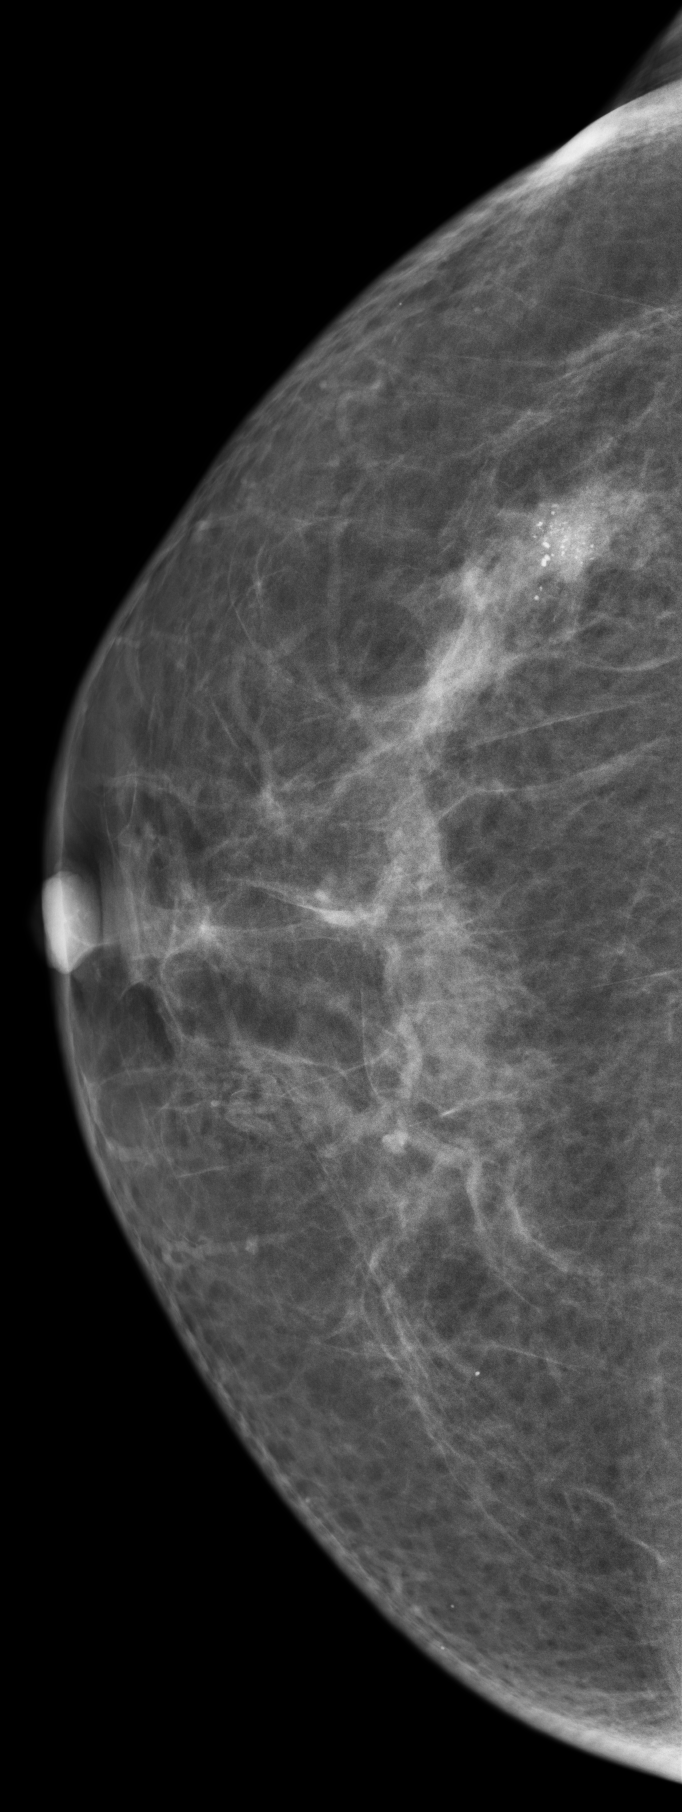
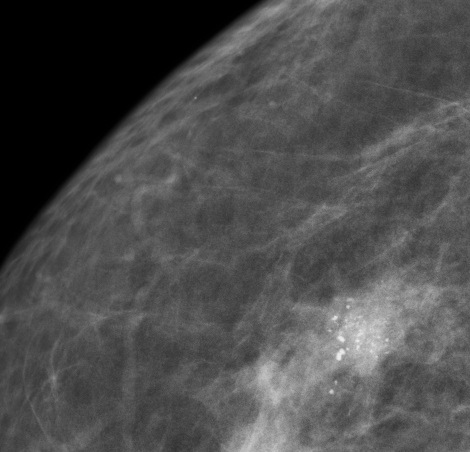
Craniocaudal (CC) view, right breast, digital mammogram.
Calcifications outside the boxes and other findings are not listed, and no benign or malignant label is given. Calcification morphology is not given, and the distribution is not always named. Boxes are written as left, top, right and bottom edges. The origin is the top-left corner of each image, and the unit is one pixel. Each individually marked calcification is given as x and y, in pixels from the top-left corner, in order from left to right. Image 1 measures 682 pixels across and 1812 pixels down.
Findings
The radiologists marked a microcalcification cluster in image 1: {"left": 508, "top": 474, "right": 617, "bottom": 616}.
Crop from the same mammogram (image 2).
A microcalcification cluster is marked in image 2 (one box): {"left": 303, "top": 268, "right": 412, "bottom": 410}.
The radiologists marked 19 calcifications individually in image 2, at {"x": 329, "y": 330}, {"x": 331, "y": 391}, {"x": 335, "y": 317}, {"x": 335, "y": 382}, {"x": 339, "y": 356}, {"x": 341, "y": 338}, {"x": 346, "y": 320}, {"x": 348, "y": 306}, {"x": 348, "y": 349}, {"x": 350, "y": 299}, {"x": 357, "y": 340}, {"x": 357, "y": 347}, {"x": 360, "y": 316}, {"x": 360, "y": 333}, {"x": 371, "y": 351}, {"x": 375, "y": 357}, {"x": 378, "y": 337}, {"x": 387, "y": 340}, {"x": 387, "y": 352}.